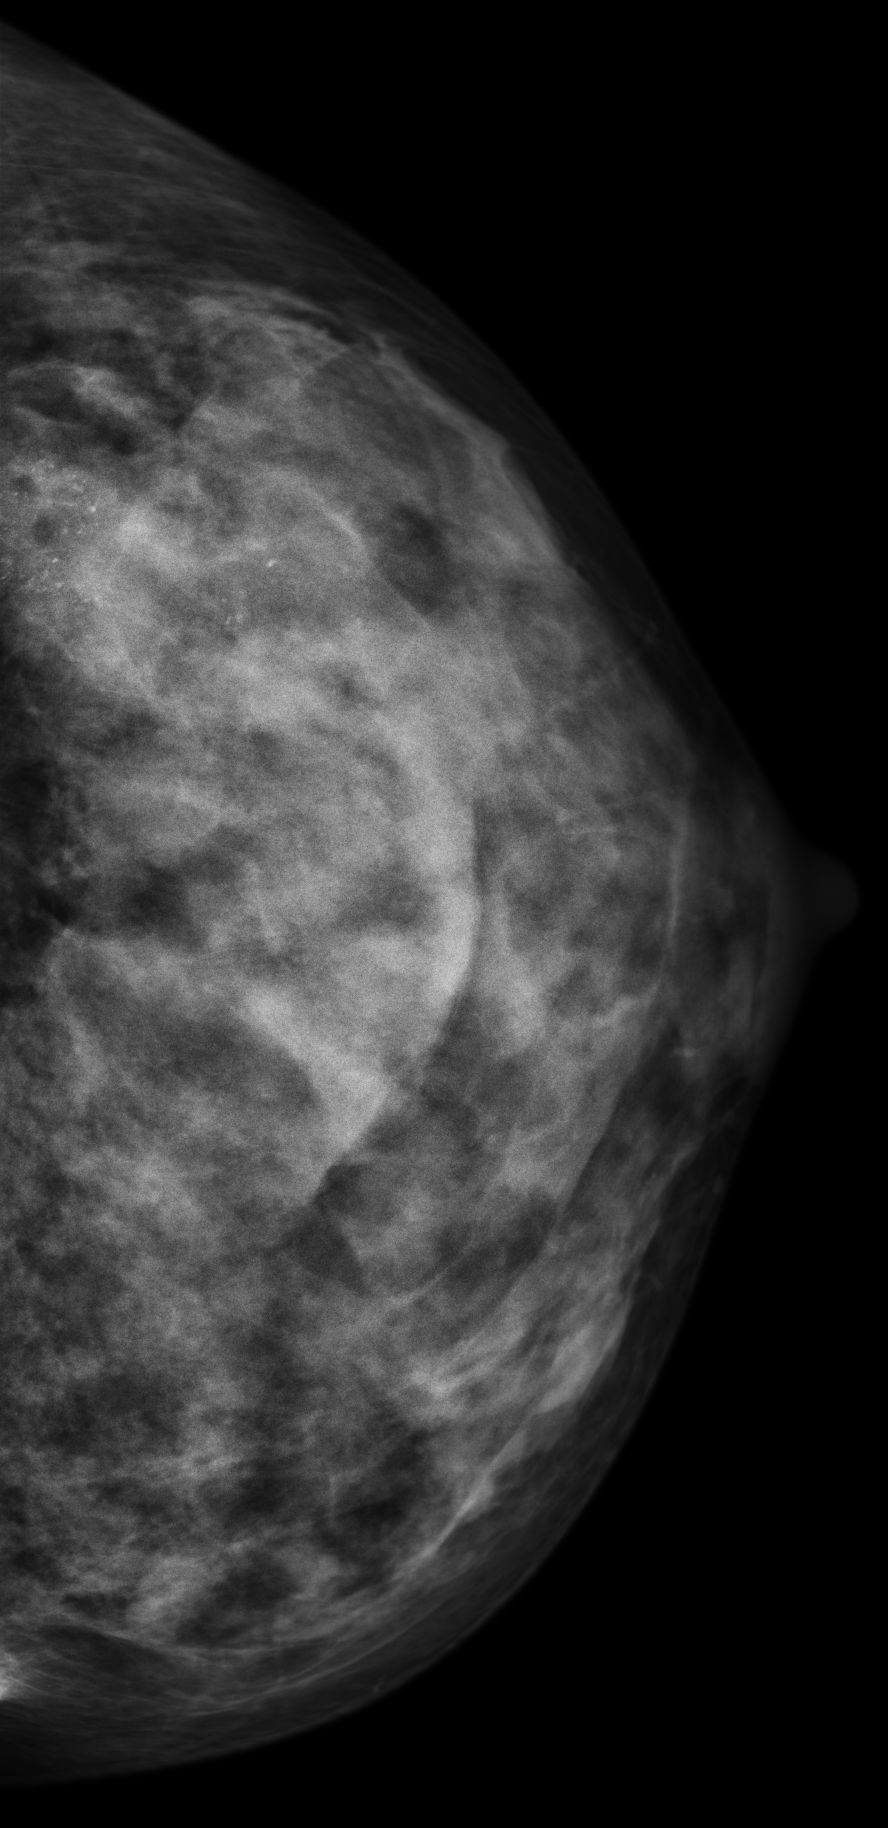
Mammogram of the left breast, CC view.
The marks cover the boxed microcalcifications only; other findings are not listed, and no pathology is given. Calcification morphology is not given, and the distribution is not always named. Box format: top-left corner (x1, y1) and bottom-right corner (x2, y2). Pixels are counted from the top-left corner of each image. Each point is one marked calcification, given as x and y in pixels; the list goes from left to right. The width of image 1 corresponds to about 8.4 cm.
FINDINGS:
Microcalcifications are marked in image 1 (one box): (x1=1, y1=445, x2=281, y2=630).
The box measures about 26 x 17 mm (width x height).
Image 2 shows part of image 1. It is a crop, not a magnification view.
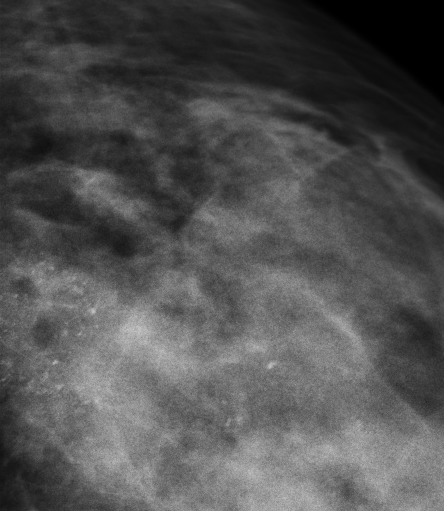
The radiologists marked microcalcifications in image 2: (x1=1, y1=247, x2=281, y2=432).
8 individual microcalcifications are marked in image 2: (x=15, y=295), (x=51, y=267), (x=55, y=362), (x=59, y=387), (x=79, y=334), (x=93, y=311), (x=227, y=424), (x=270, y=365).